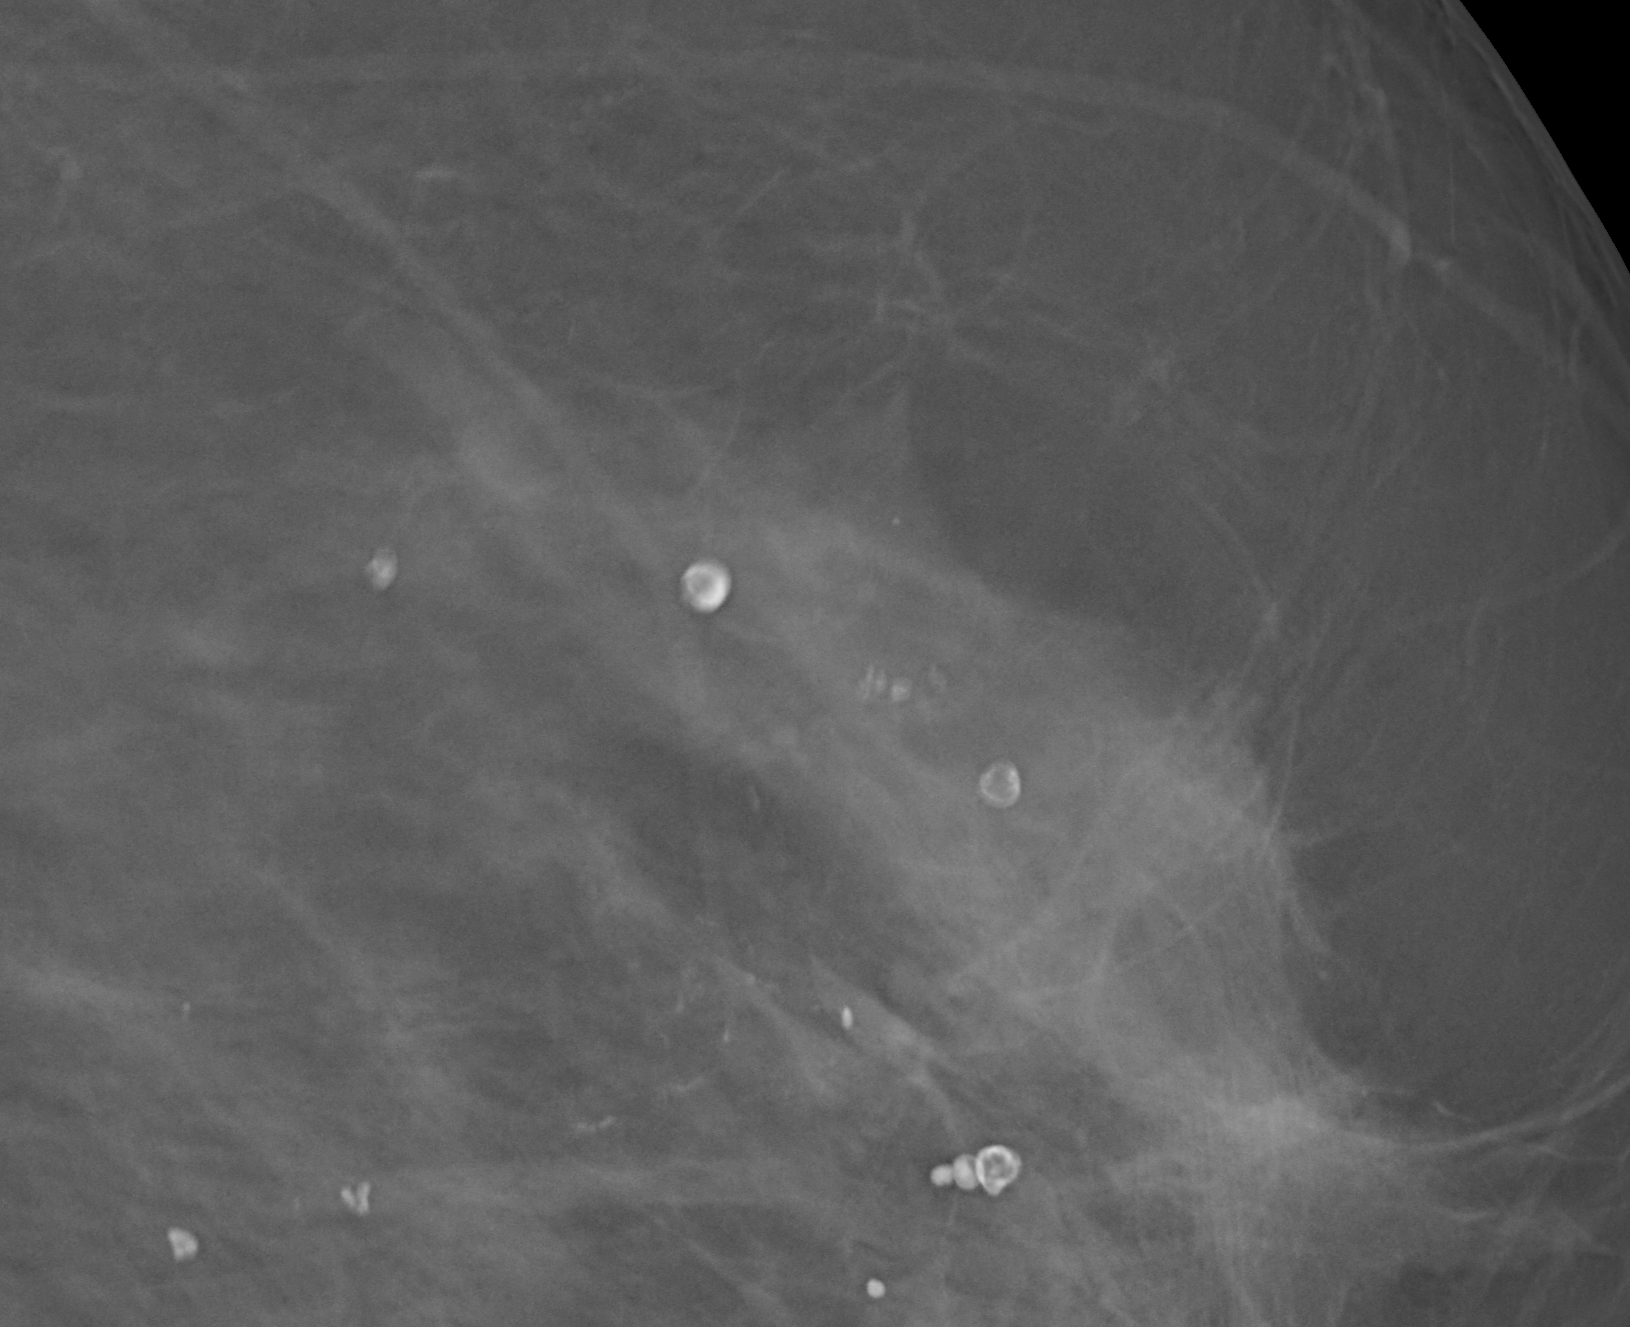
Part of a mammogram, cropped from the full view.
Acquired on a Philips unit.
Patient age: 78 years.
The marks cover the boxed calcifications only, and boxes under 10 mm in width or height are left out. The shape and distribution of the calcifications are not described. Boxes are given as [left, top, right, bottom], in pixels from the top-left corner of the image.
In the image, one box marks microcalcifications, at [537, 652, 964, 1168].